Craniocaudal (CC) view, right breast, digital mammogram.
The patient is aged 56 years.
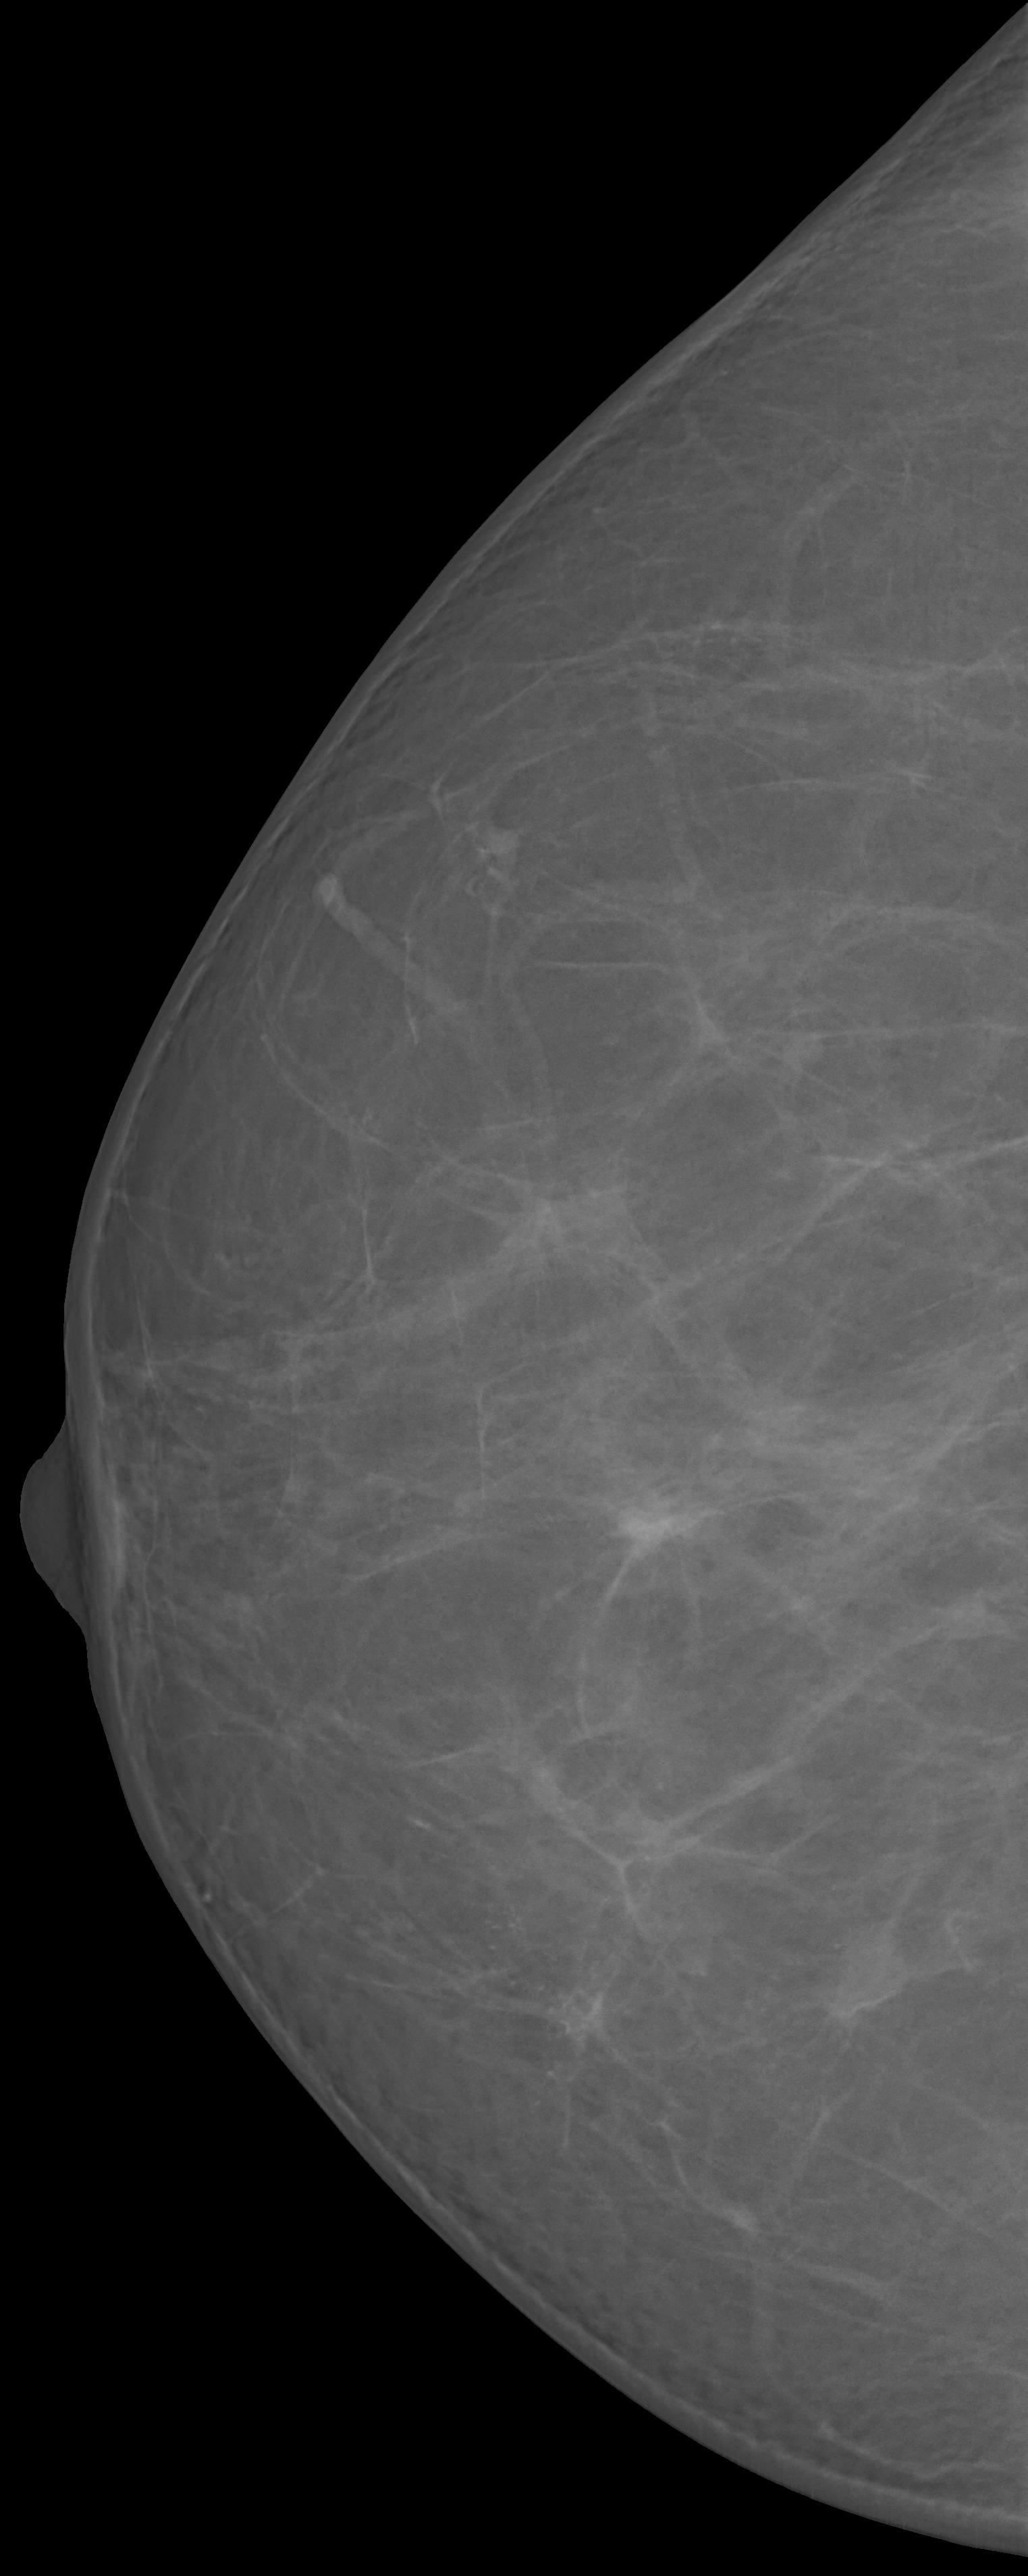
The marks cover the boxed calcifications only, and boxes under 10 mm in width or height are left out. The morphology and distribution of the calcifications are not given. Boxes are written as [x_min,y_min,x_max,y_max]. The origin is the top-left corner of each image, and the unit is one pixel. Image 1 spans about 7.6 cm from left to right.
Microcalcifications are marked in image 1 (one box): [481,1856,670,2093].
Size of the box: about 14 x 18 mm (width x height).
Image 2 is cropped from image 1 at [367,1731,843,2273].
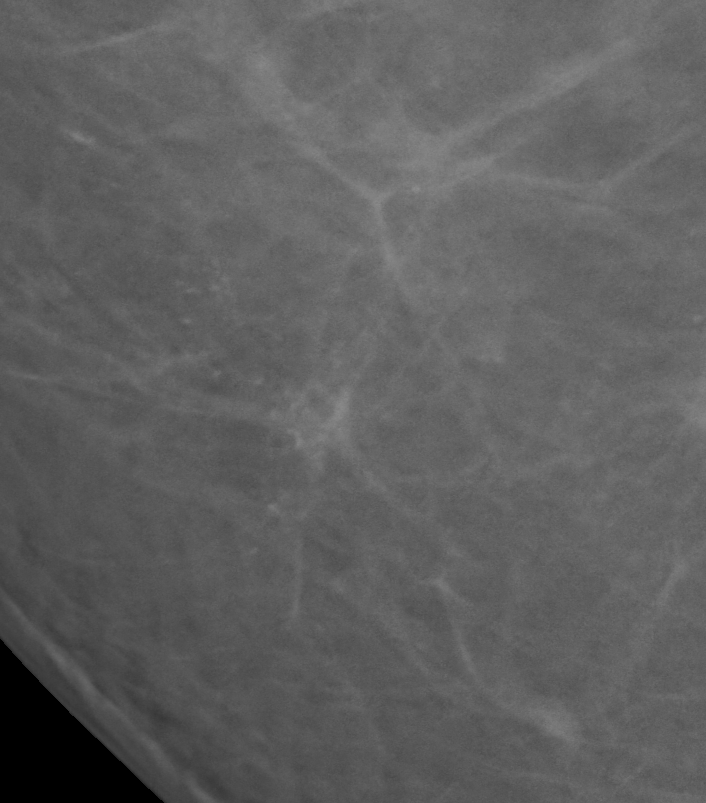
The radiologists marked microcalcifications in image 2: [169,186,450,536].